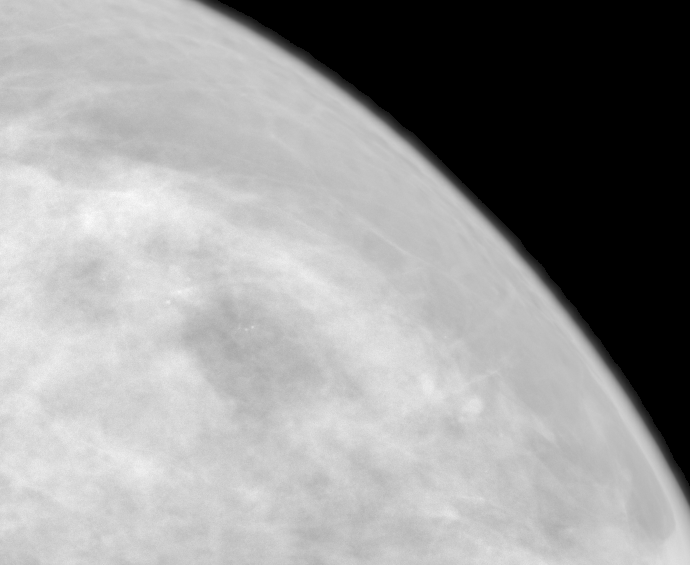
This image is cropped from a mammogram.
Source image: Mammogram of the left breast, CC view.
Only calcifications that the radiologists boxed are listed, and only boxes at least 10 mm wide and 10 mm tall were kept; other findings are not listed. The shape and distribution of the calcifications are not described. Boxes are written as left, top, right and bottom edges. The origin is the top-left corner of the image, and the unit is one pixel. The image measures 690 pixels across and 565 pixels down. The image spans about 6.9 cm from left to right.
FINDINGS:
Marked: calcifications, at (left=85, top=220, right=274, bottom=351).
The box measures about 19 x 13 mm (width x height).